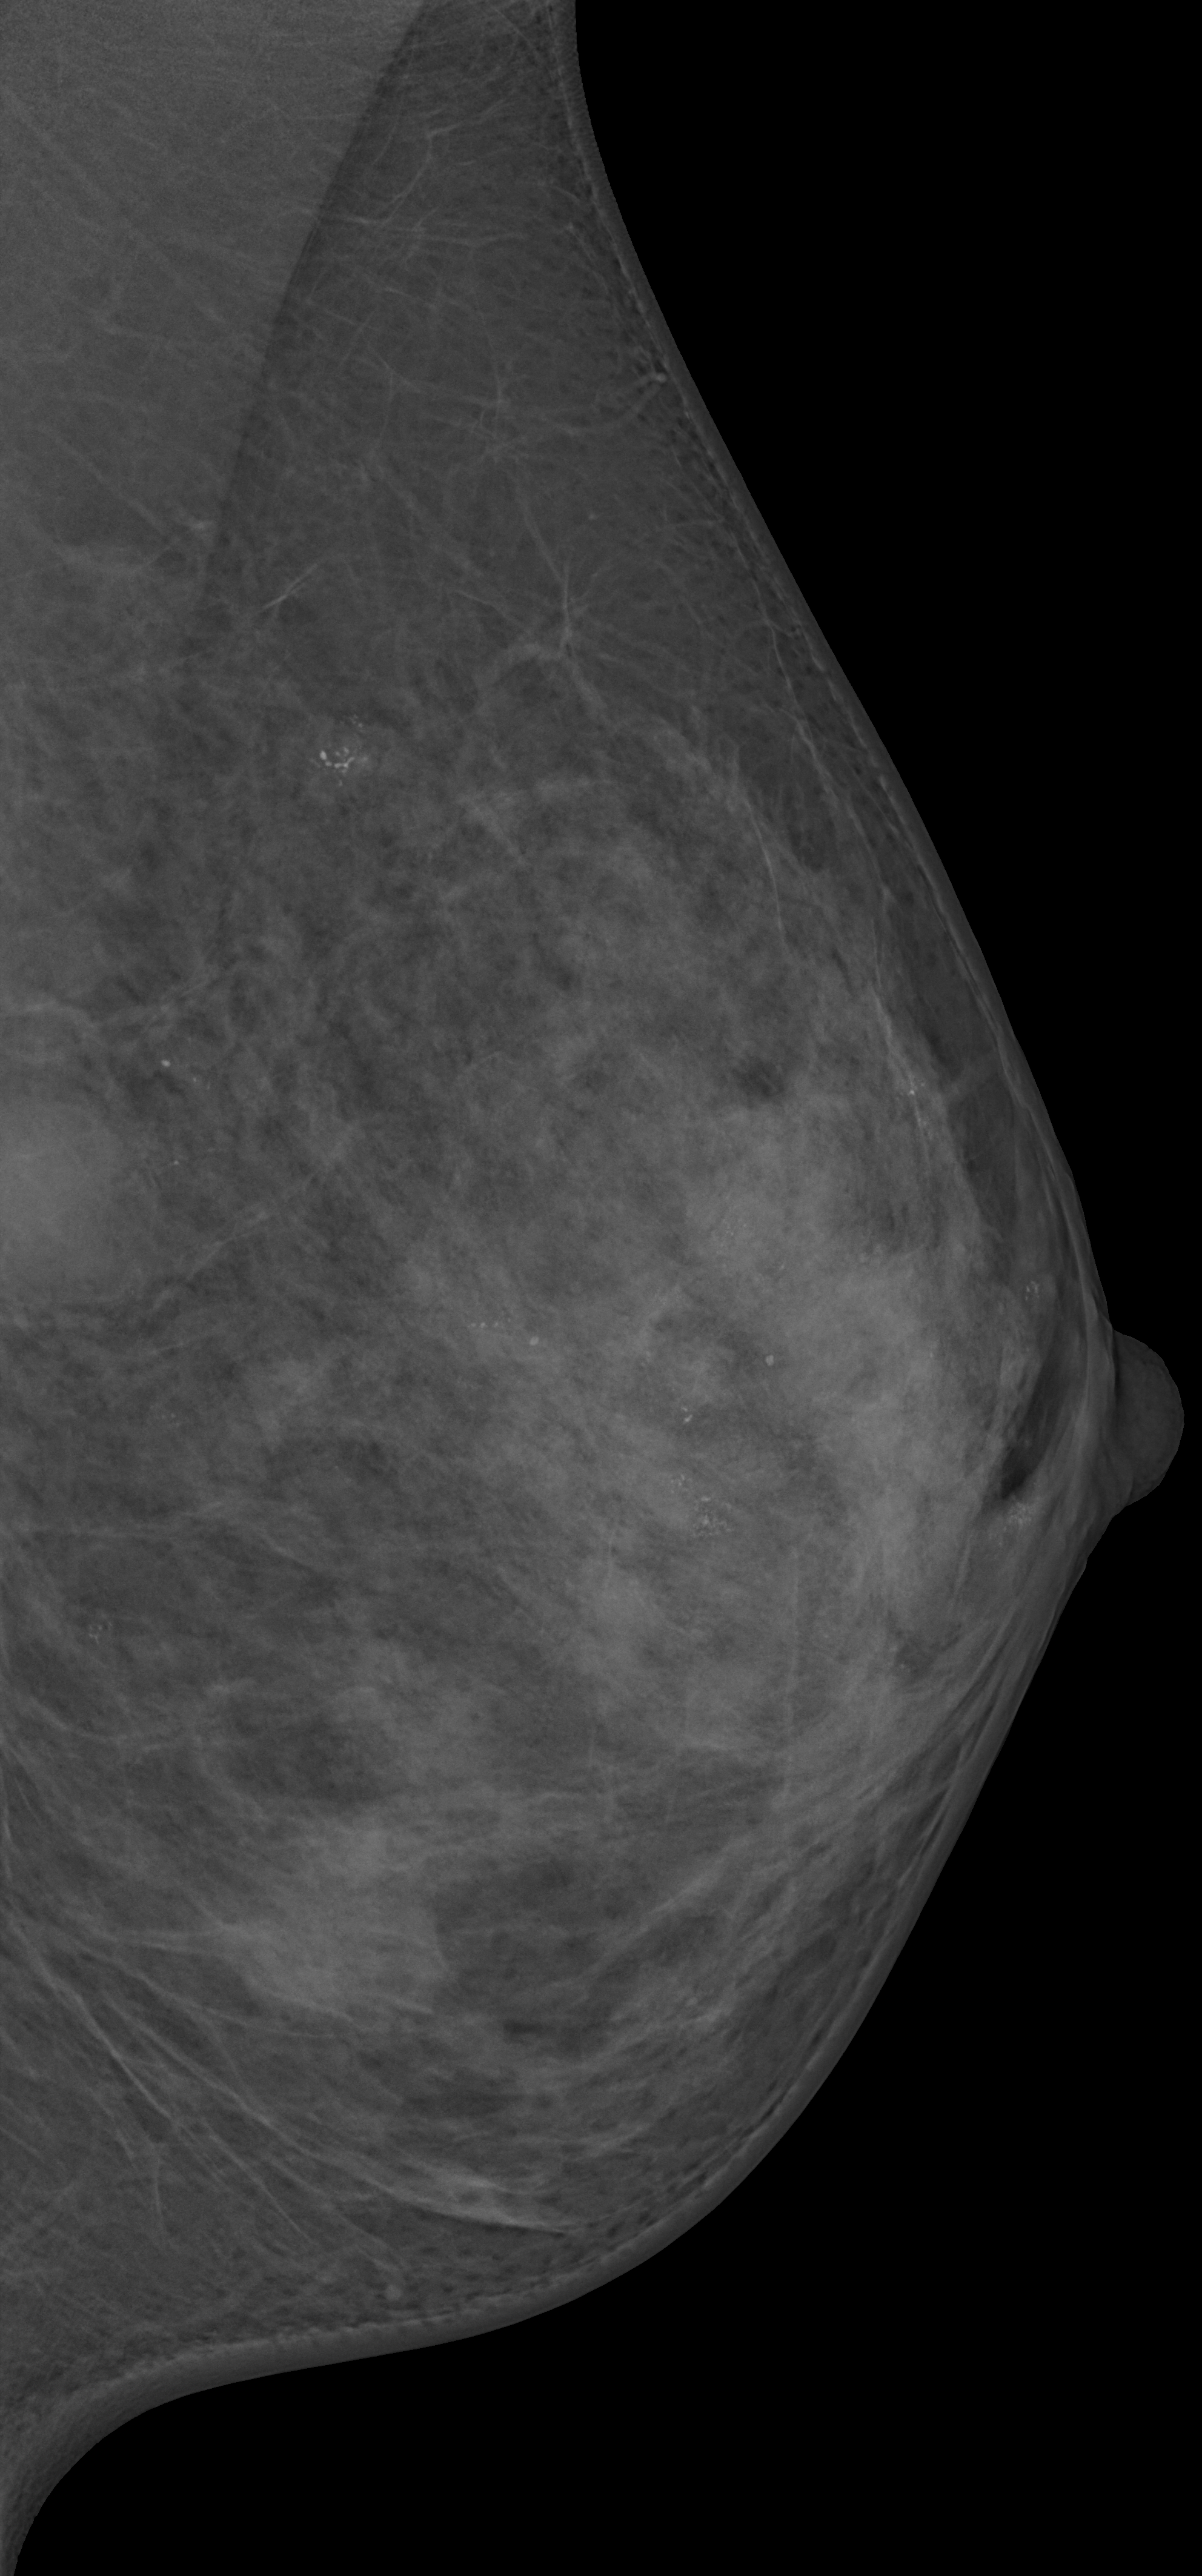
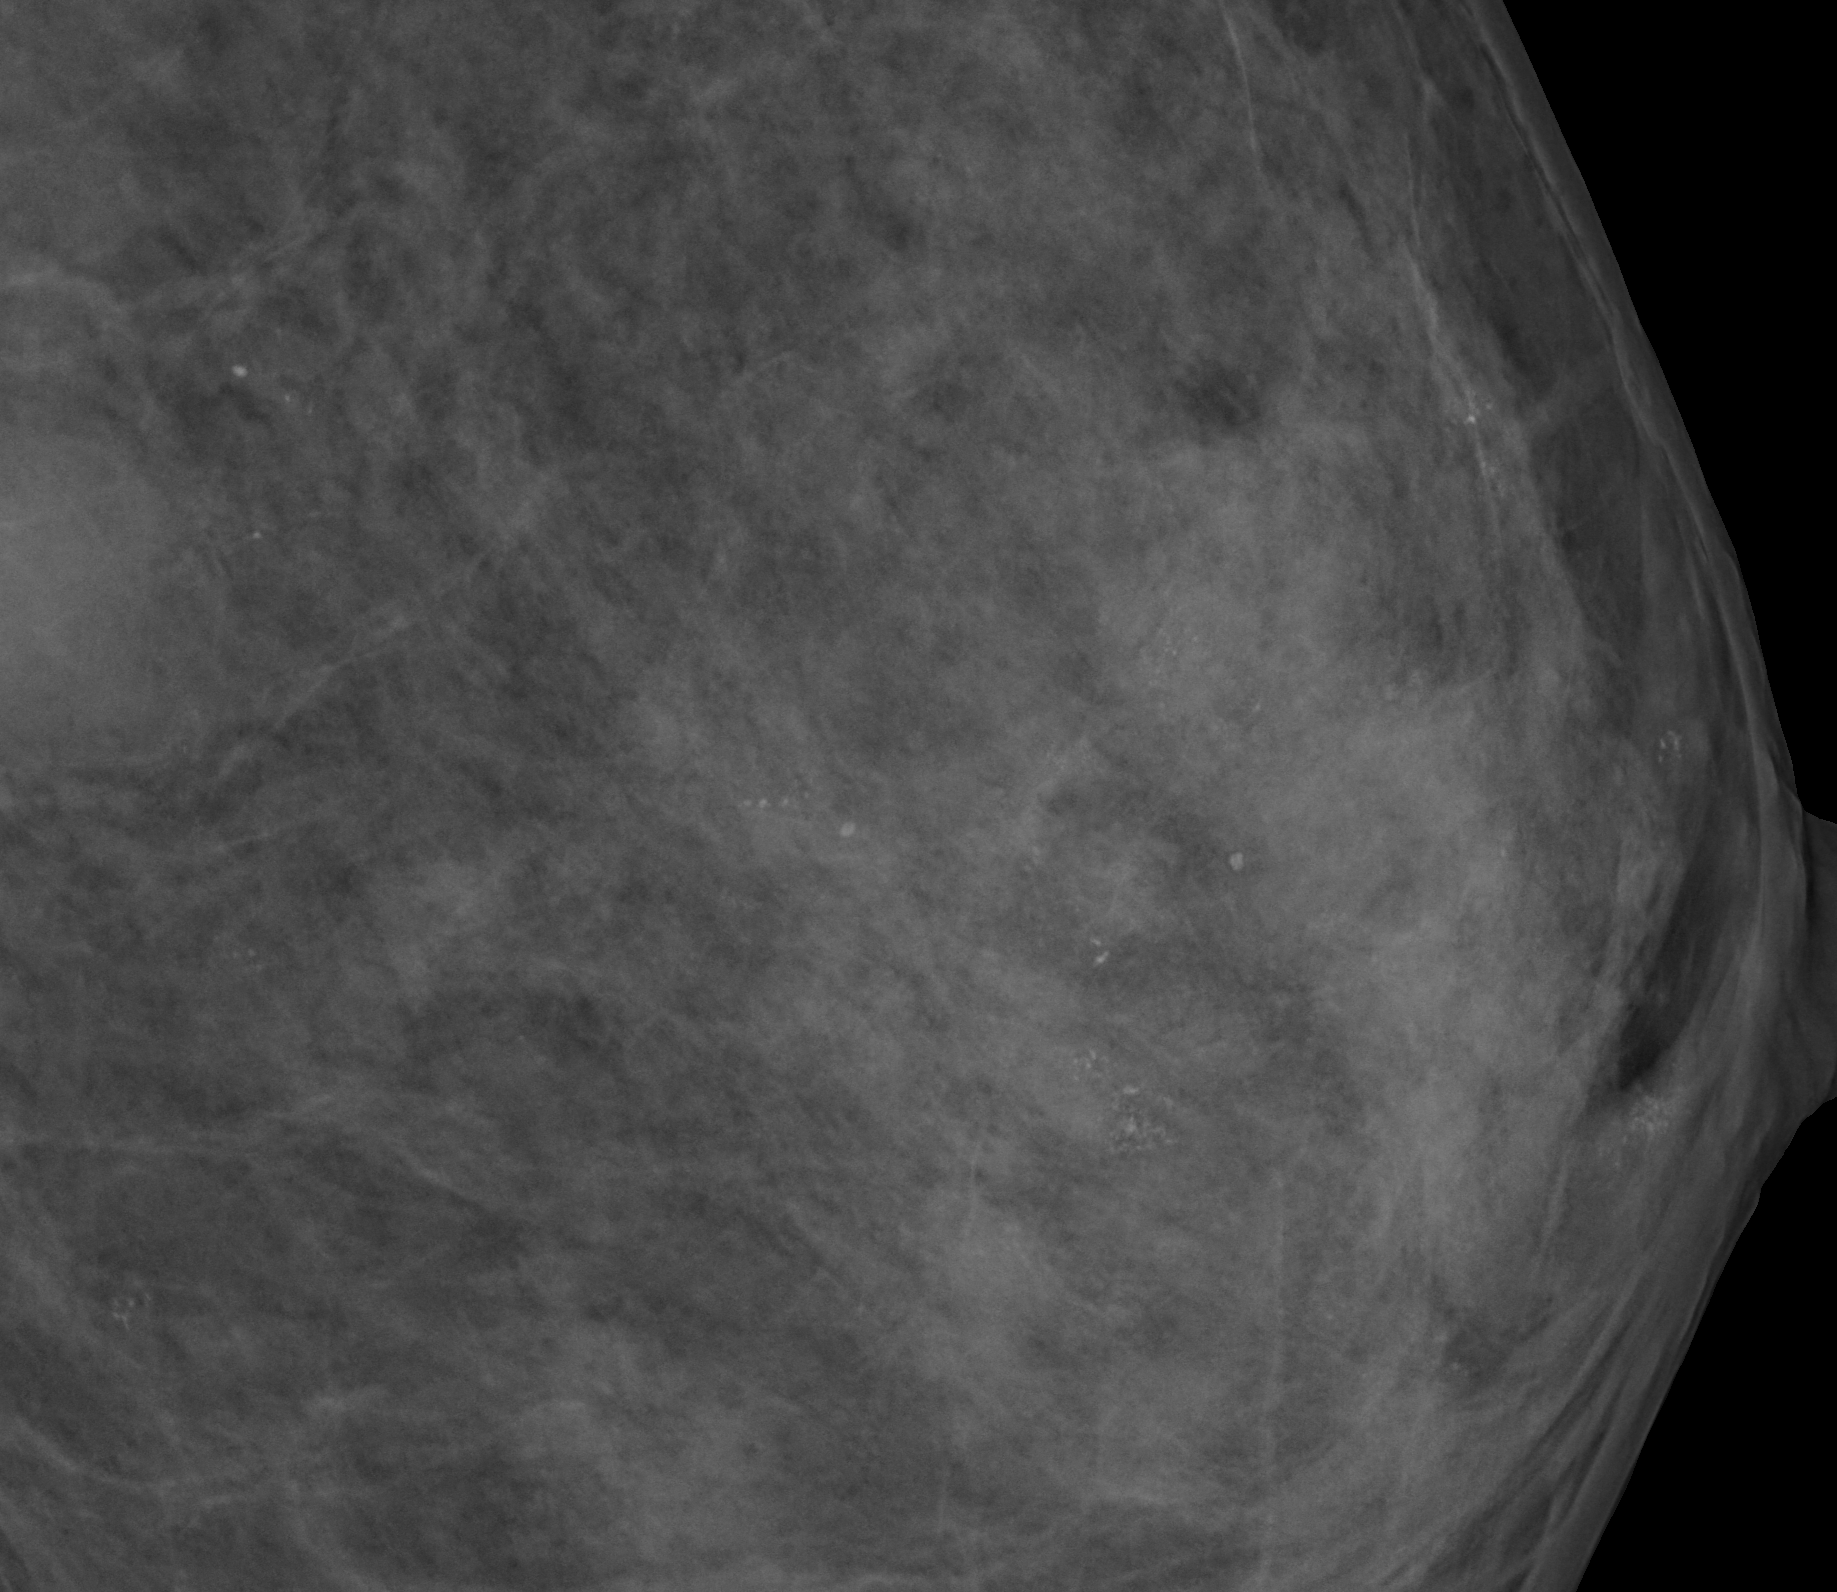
This is the MLO view of the left breast.
The image comes from a Philips system.
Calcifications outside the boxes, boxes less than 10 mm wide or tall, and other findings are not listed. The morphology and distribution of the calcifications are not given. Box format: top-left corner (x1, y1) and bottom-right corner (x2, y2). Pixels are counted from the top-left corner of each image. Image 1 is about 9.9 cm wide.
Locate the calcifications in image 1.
The radiologists marked microcalcifications in image 1: (x1=400, y1=1067, x2=1043, y2=1694).
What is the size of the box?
The box measures about 53 x 52 mm (width x height).
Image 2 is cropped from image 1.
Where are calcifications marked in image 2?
In image 2, one box marks microcalcifications, at (x1=626, y1=378, x2=1687, y2=1412).